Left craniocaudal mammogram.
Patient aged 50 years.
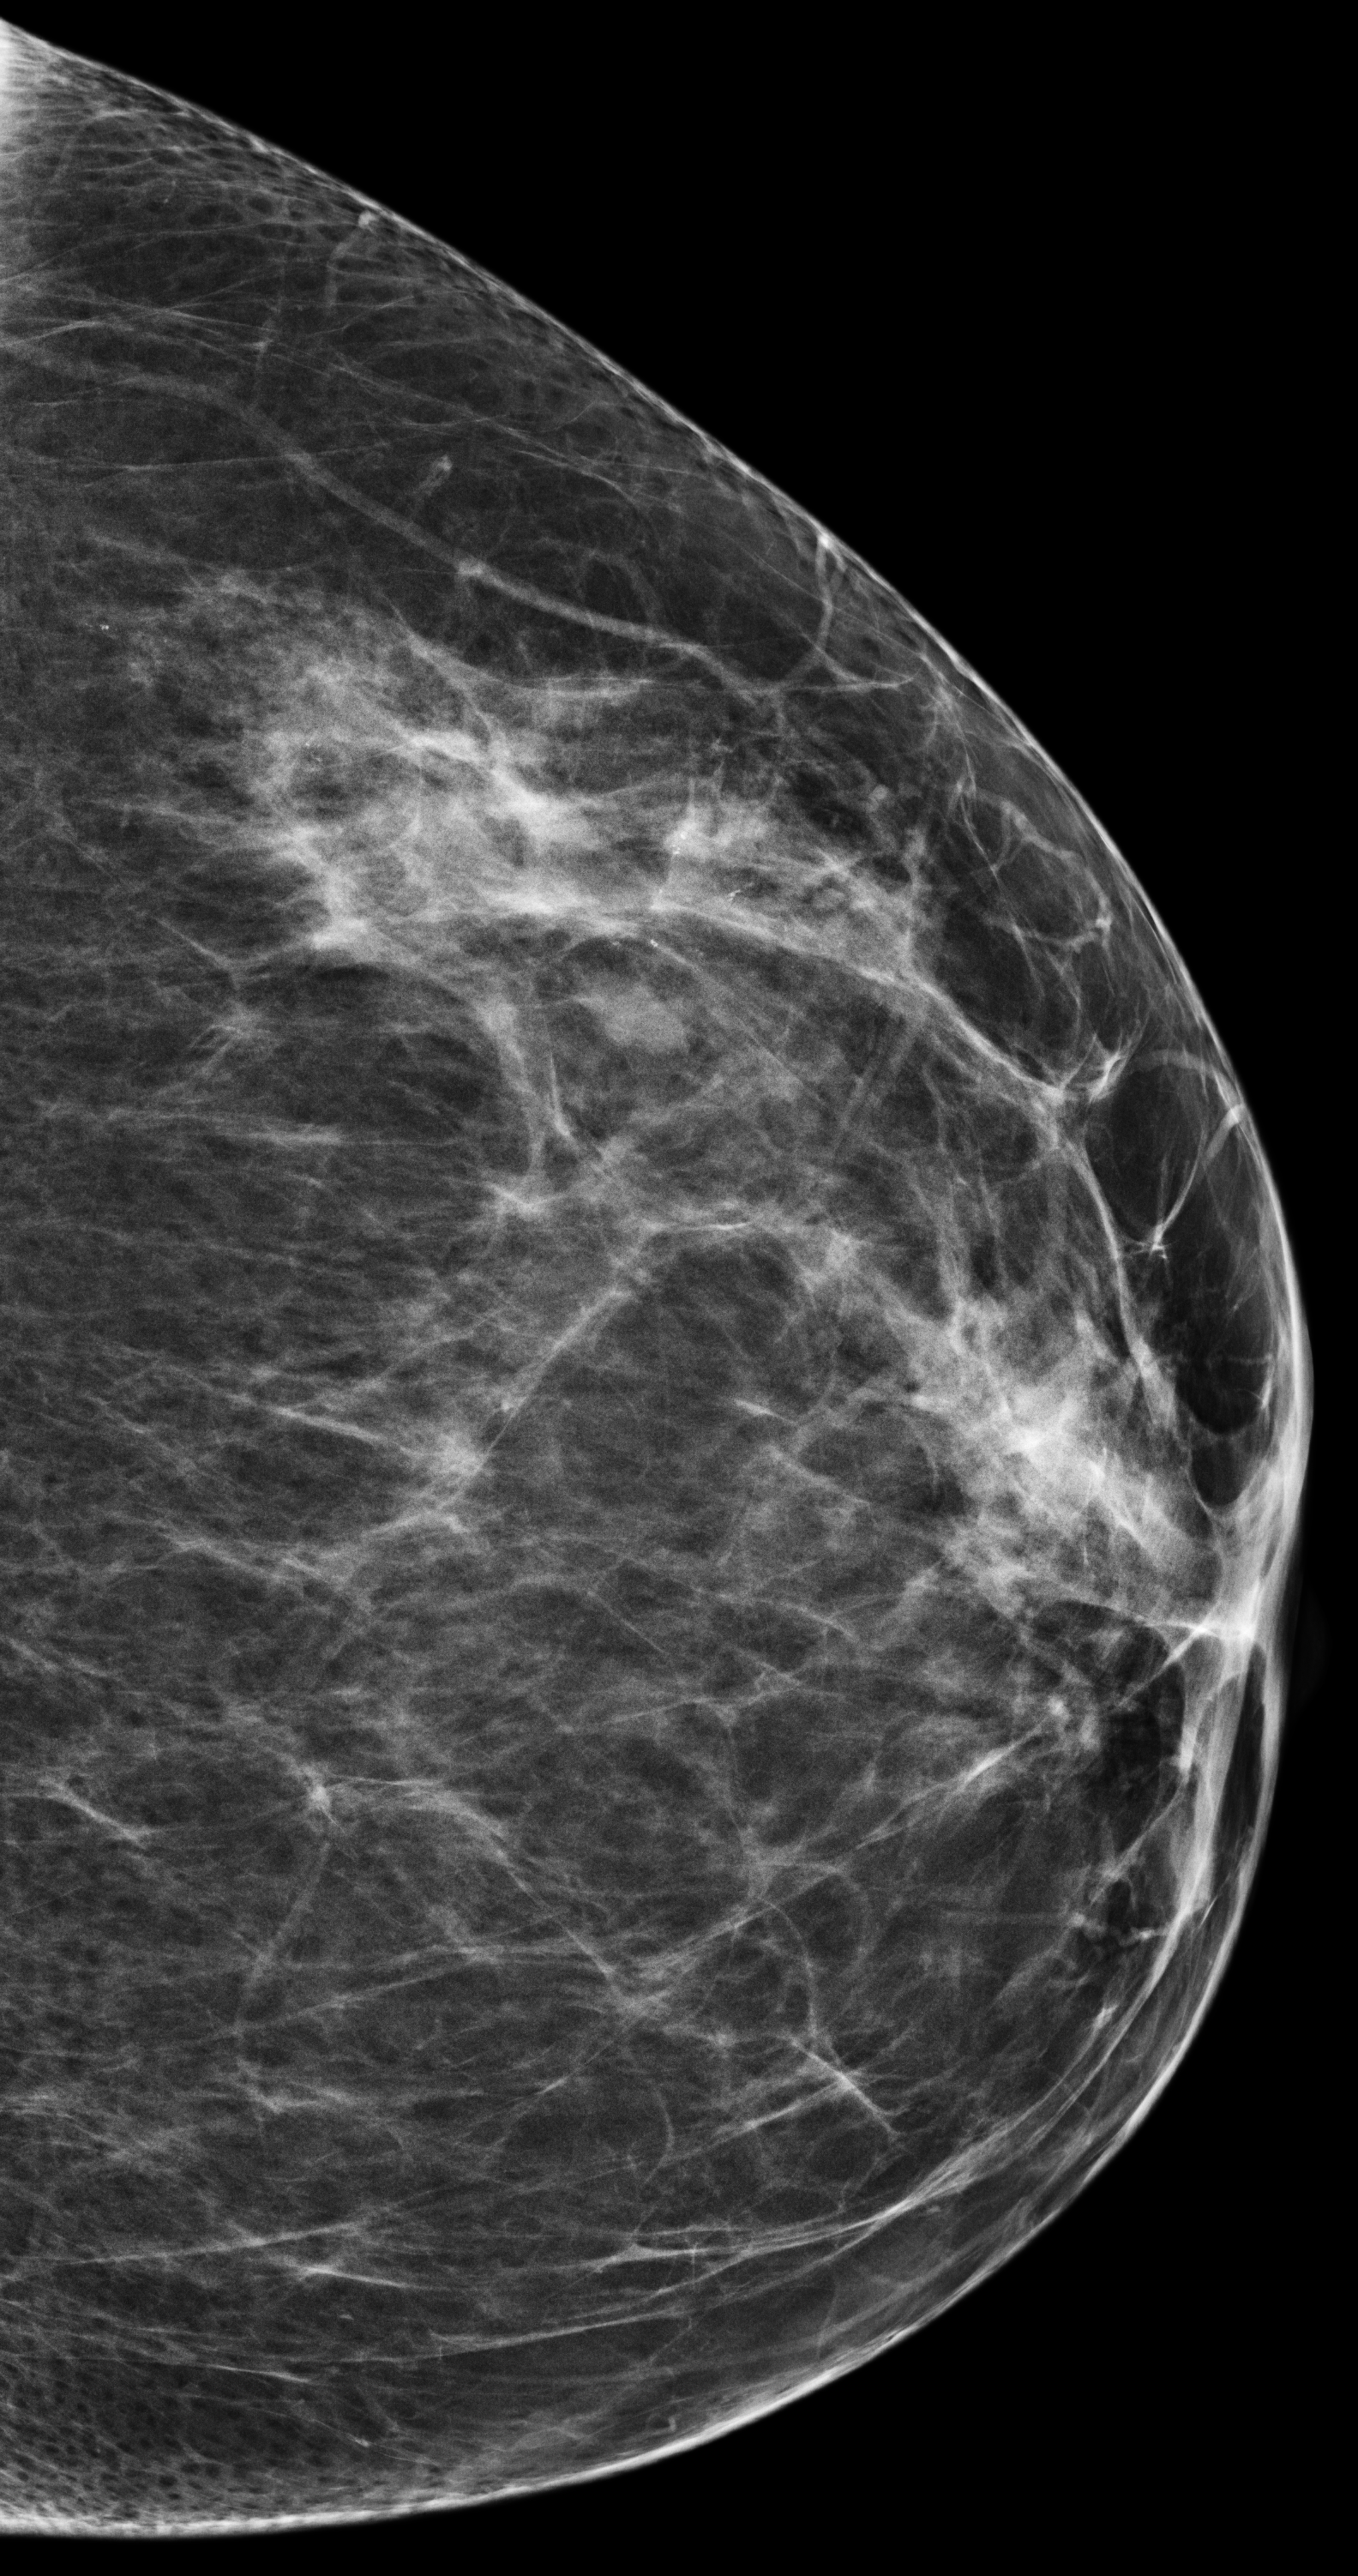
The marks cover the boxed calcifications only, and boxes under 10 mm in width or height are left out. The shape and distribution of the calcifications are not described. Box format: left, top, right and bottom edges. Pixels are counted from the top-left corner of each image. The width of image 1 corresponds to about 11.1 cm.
{"image": 1, "finding": "microcalcifications", "boxes": [{"left": 626, "top": 835, "right": 801, "bottom": 964}], "box_sizes": ["14 x 11 mm"]}
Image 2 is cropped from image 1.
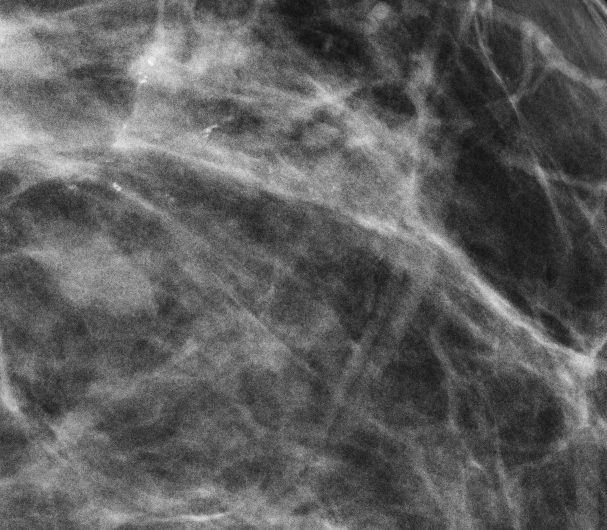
{"image": 2, "finding": "microcalcifications", "boxes": [{"left": 84, "top": 61, "right": 288, "bottom": 211}]}